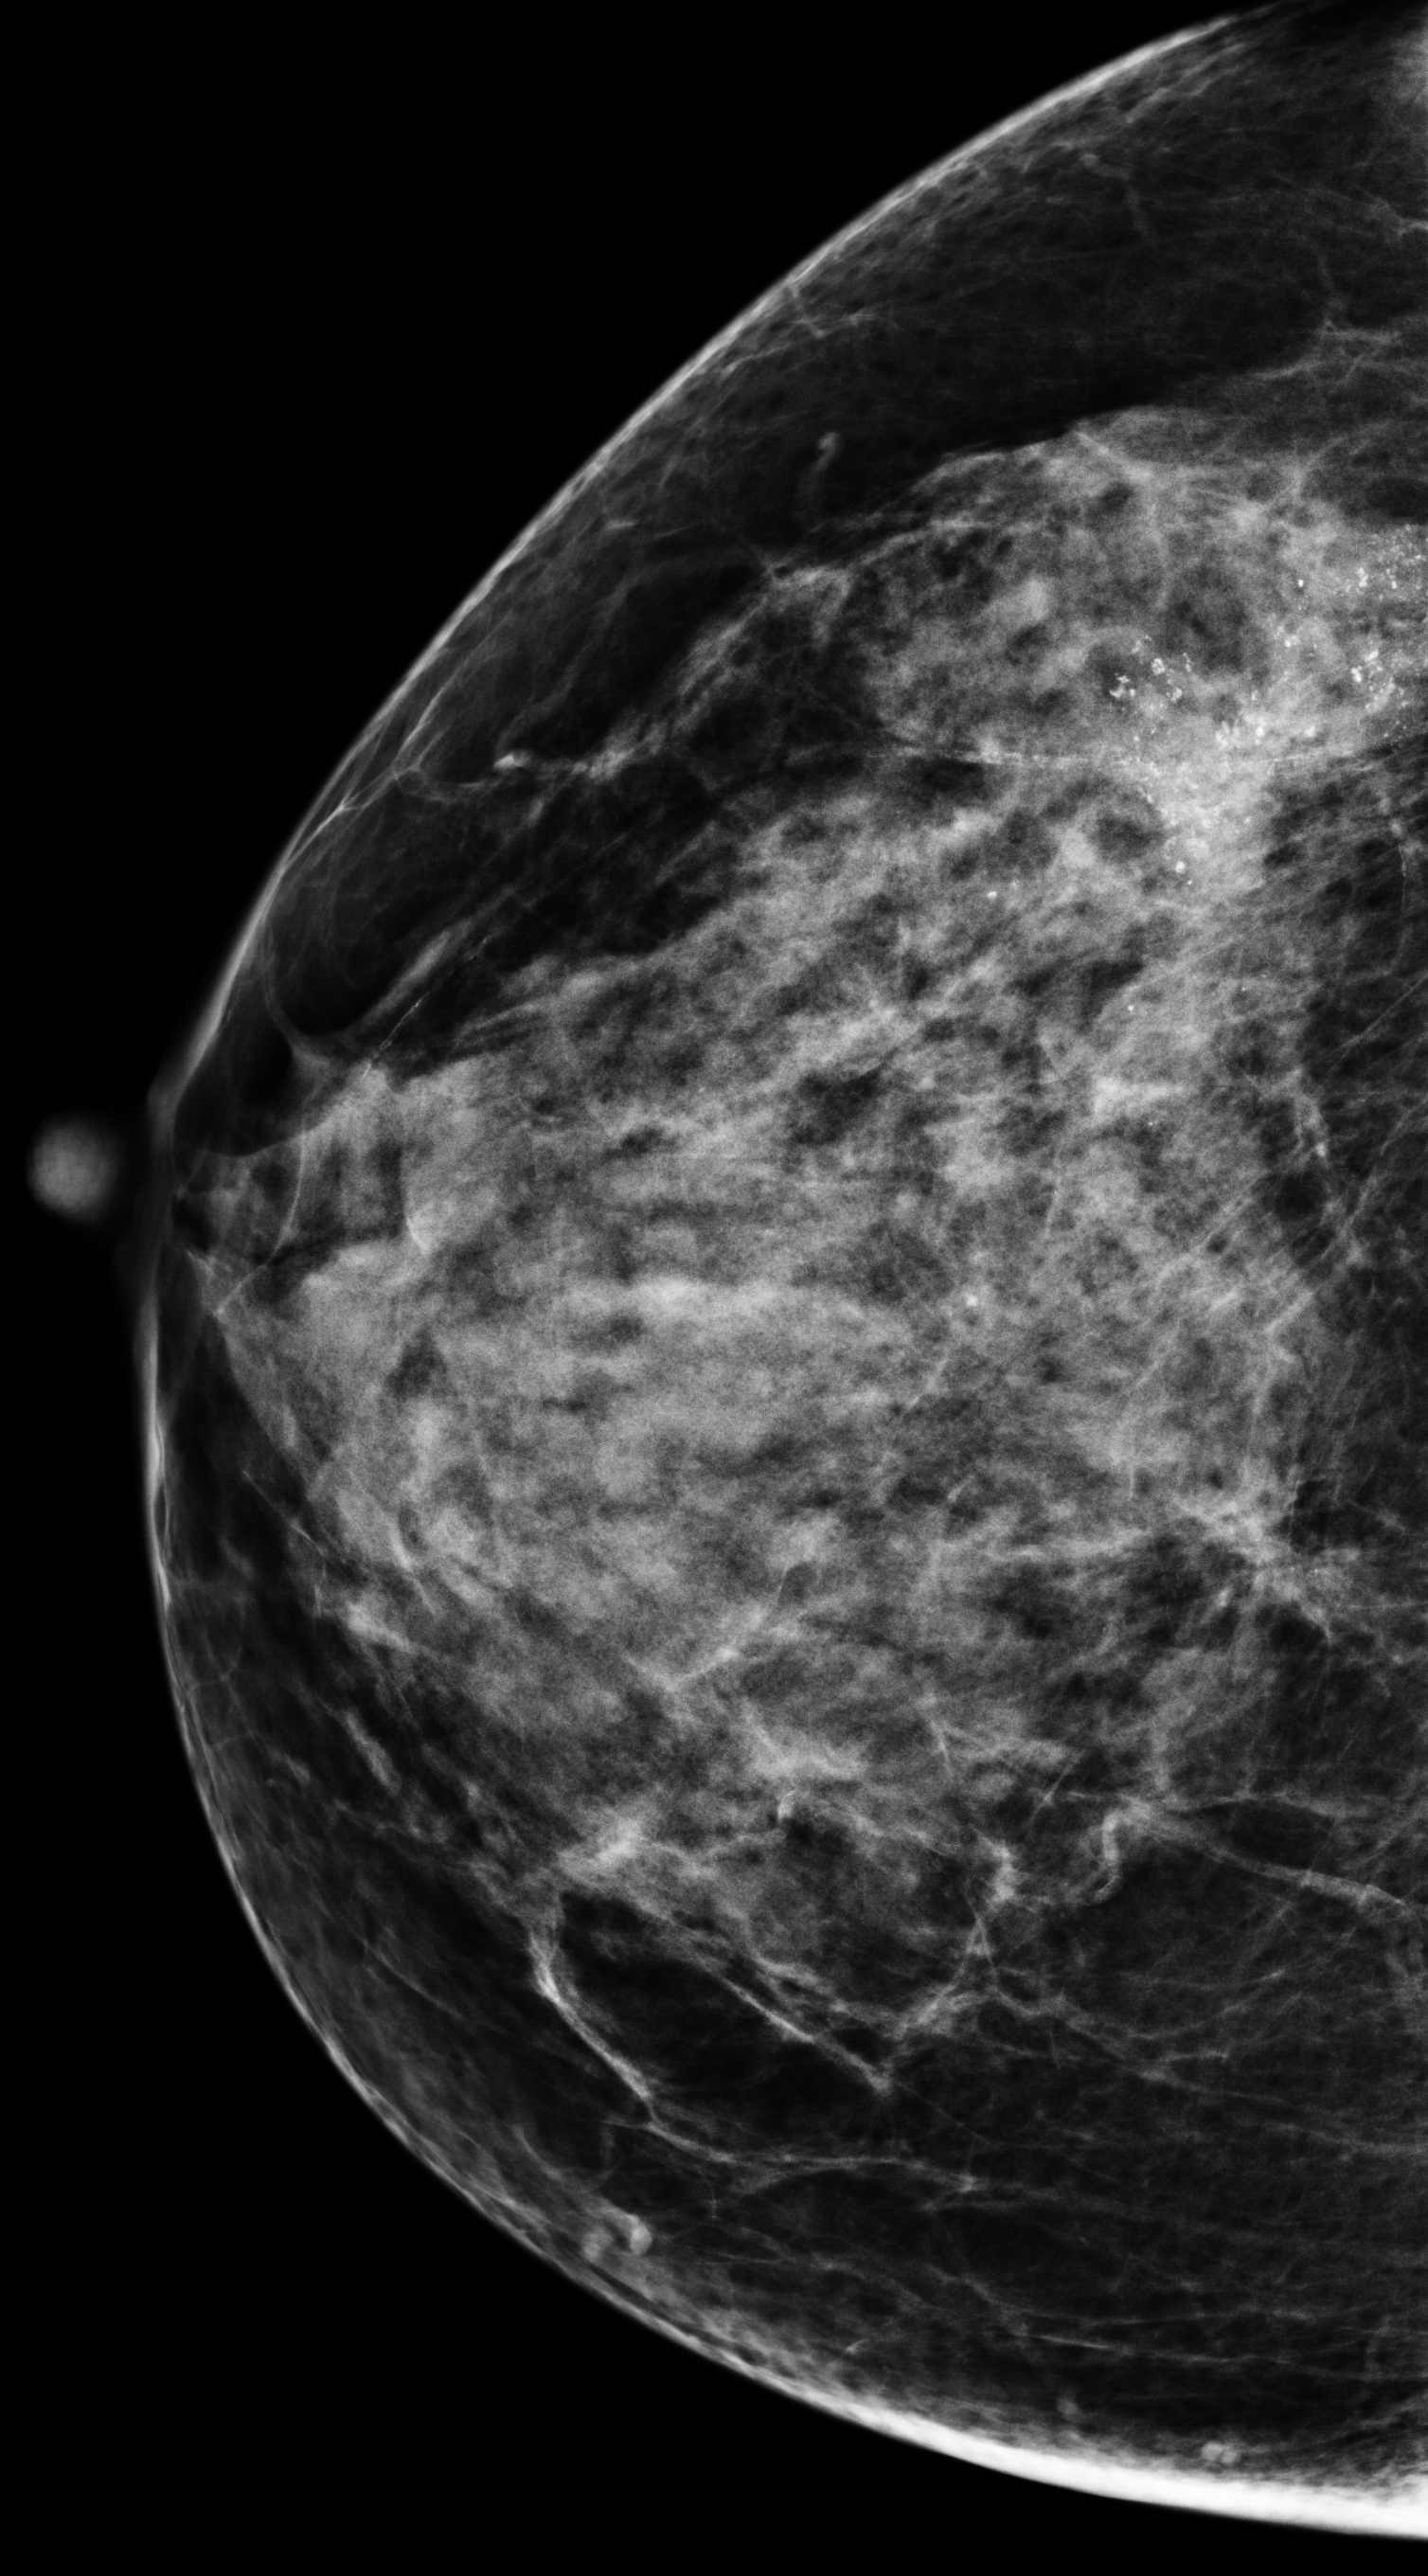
CC view, right breast, digital mammogram.
Acquired on a Hologic unit.
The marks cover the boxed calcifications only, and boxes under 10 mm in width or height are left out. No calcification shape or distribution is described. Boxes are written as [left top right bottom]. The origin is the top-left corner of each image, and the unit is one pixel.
Microcalcifications are marked in image 1 (one box): [1105 517 1428 905].
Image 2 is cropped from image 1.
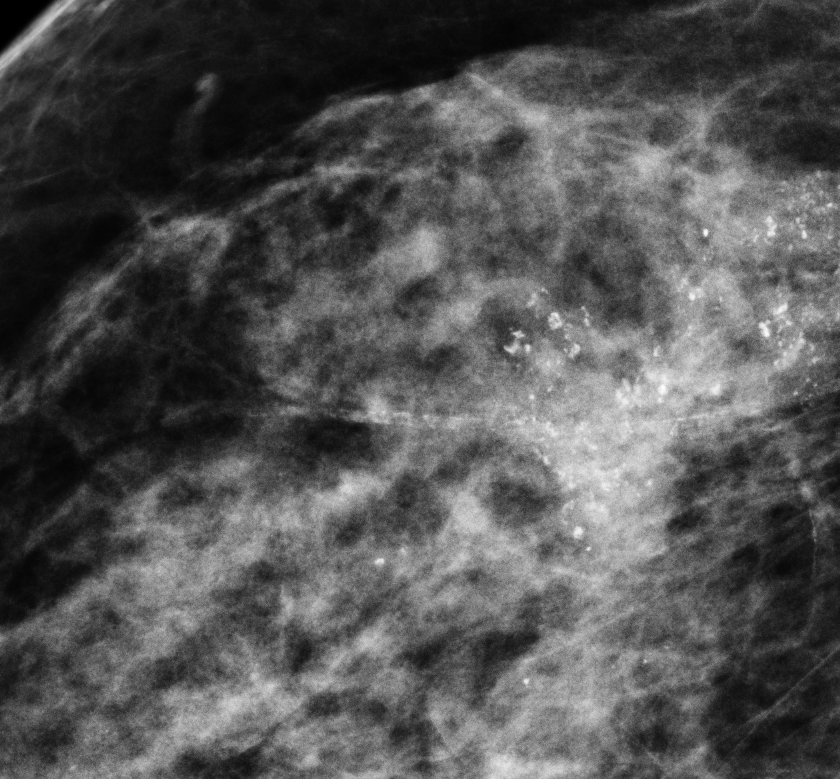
In image 2, the box around the marked calcifications lies at [499 163 840 573].